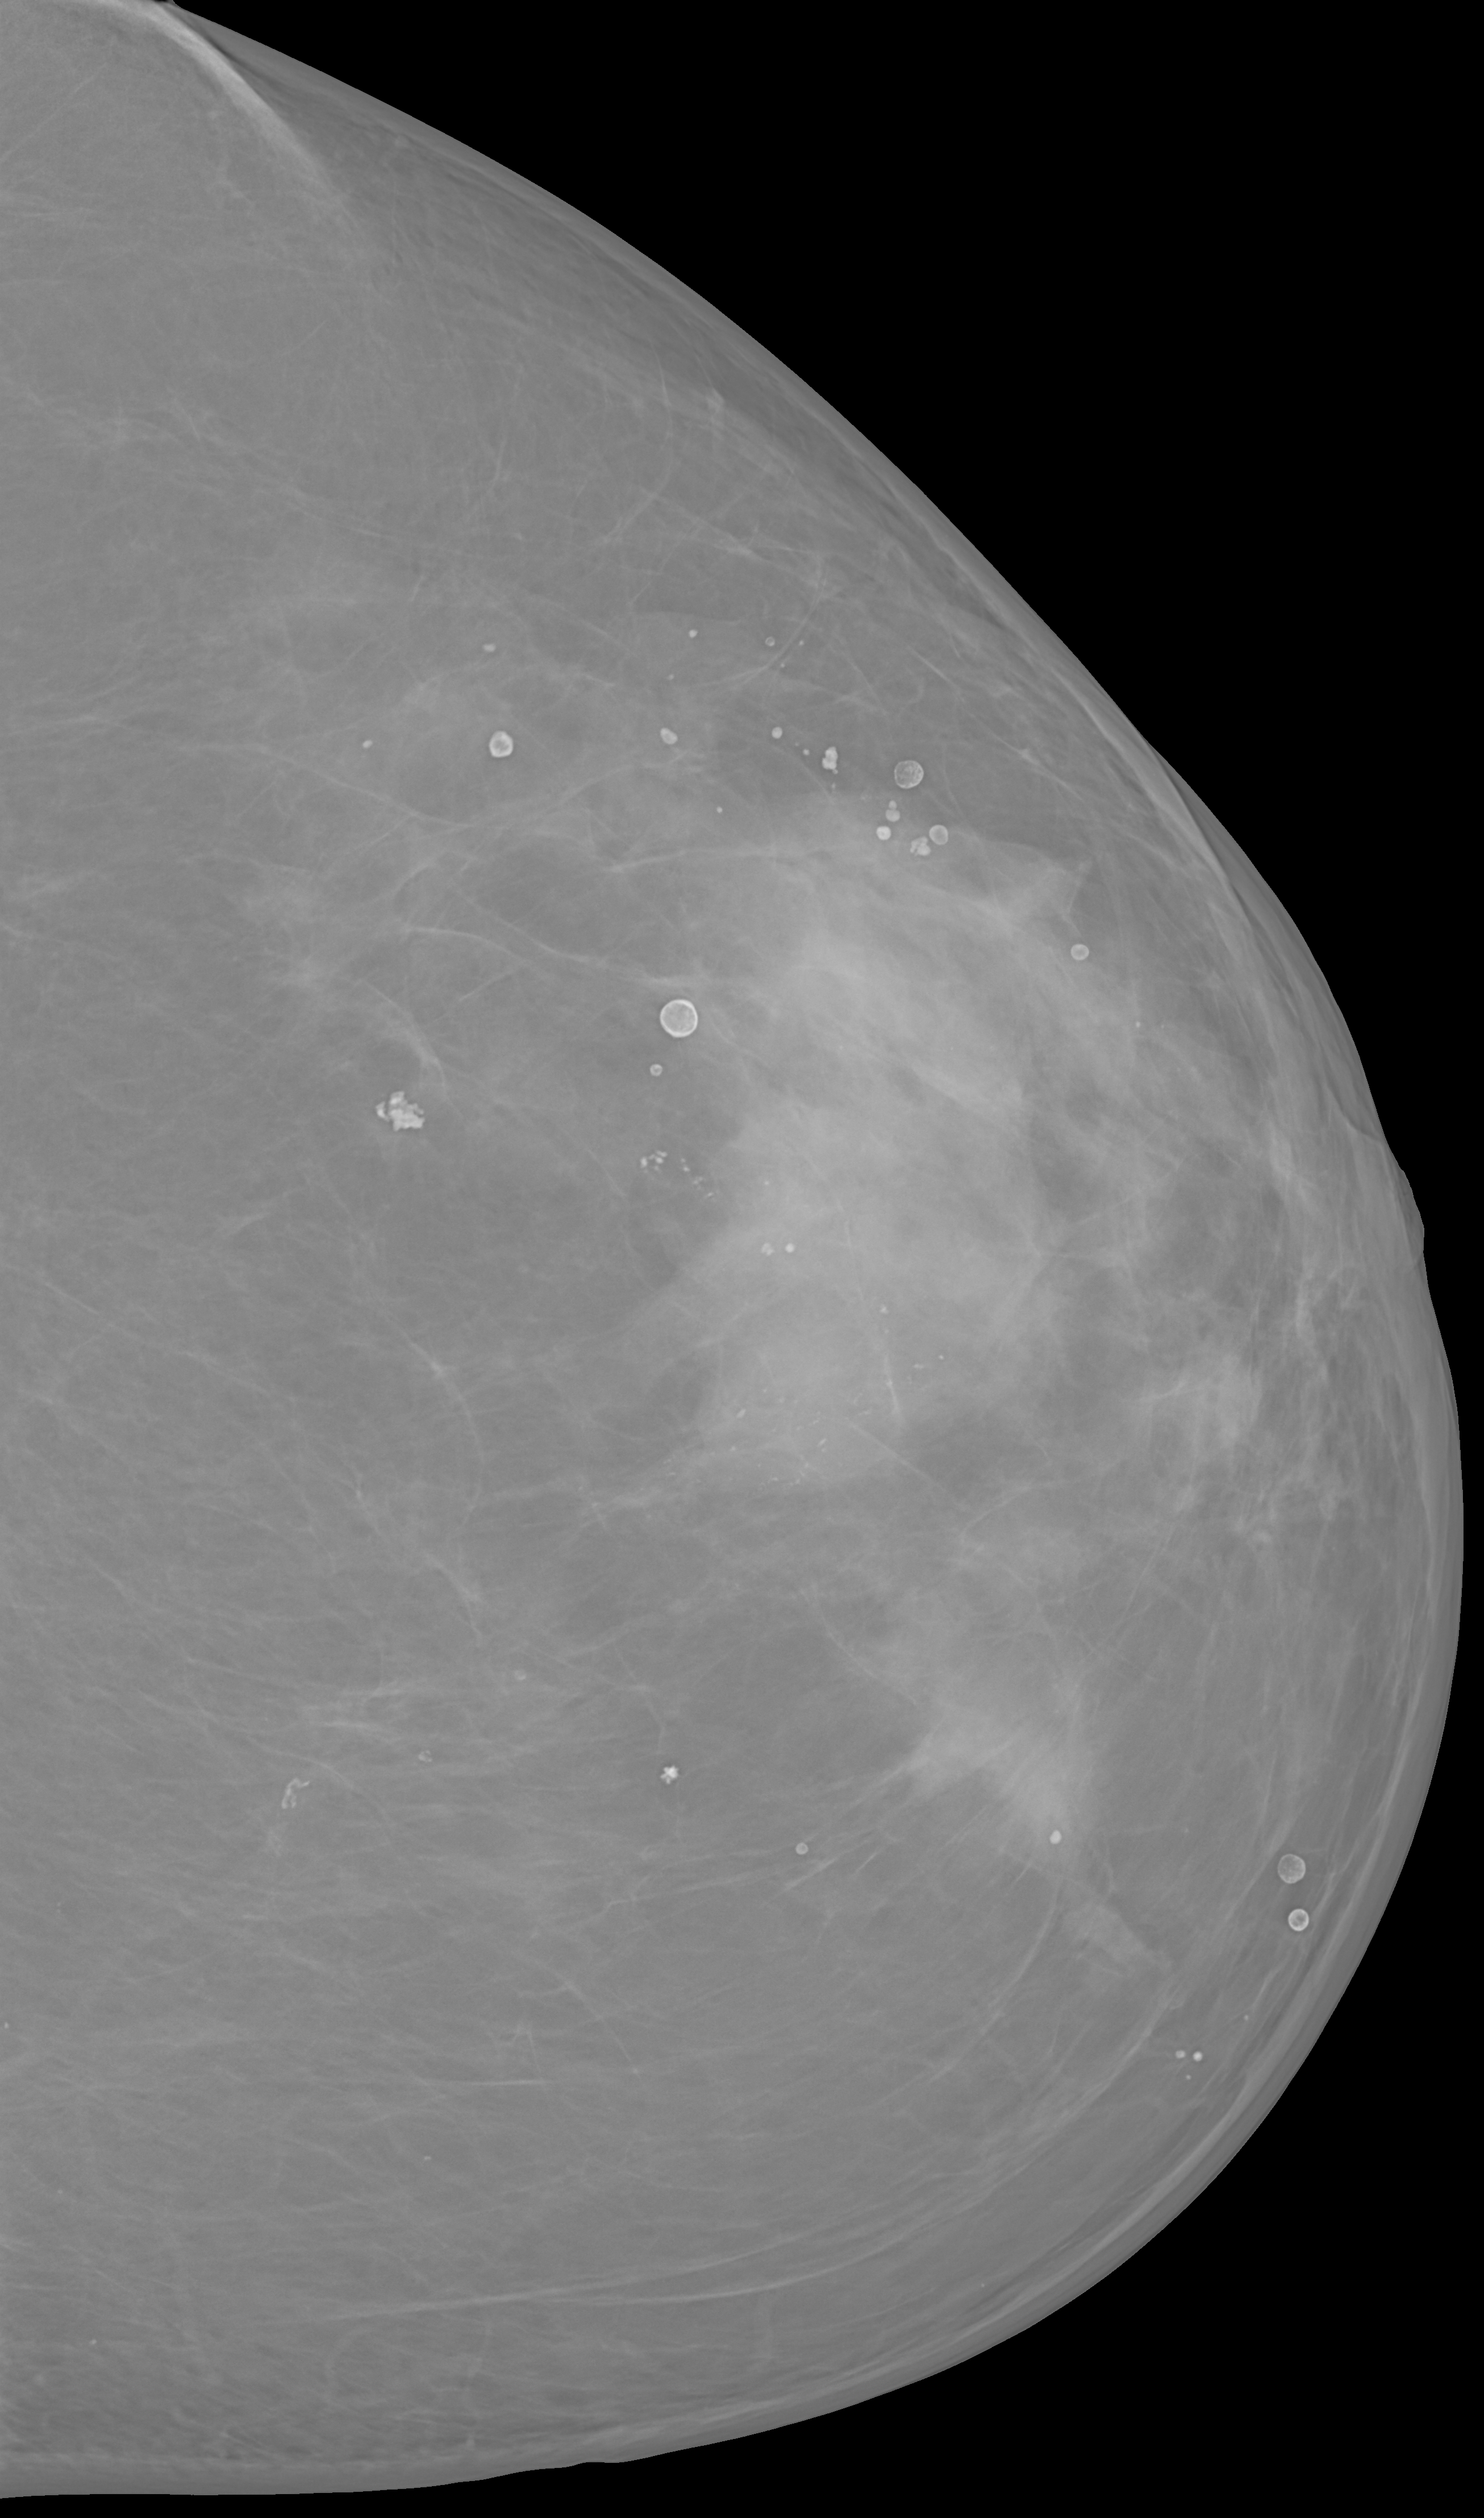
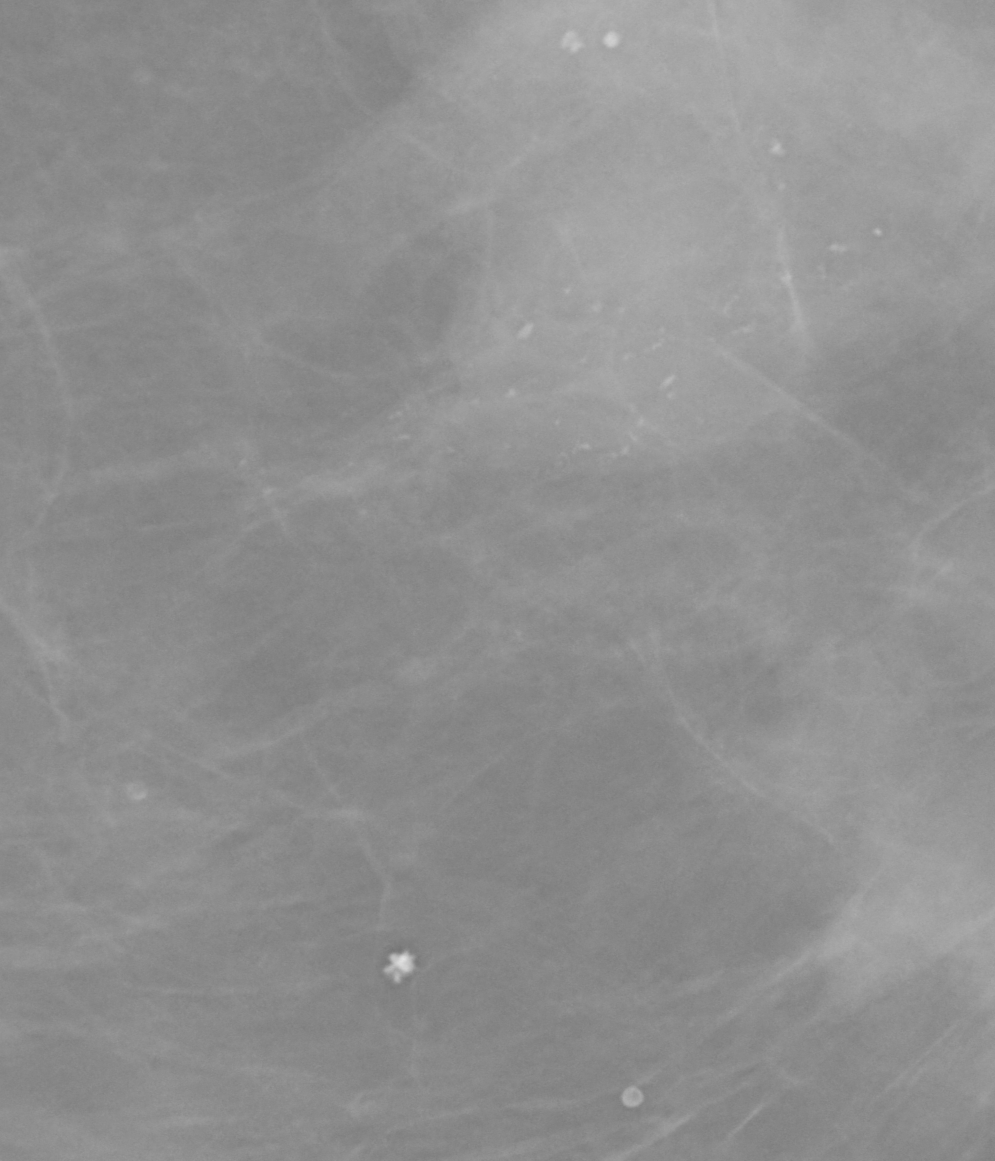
Craniocaudal (CC) view, left breast, digital mammogram.
Mammography unit: Philips.
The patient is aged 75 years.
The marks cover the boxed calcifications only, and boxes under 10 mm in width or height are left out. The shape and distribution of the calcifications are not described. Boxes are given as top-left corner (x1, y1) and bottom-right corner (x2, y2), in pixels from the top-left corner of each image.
Calcifications are marked in image 1 (one box): {"x1": 570, "y1": 1349, "x2": 960, "y2": 1544}.
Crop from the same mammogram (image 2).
Within this crop (image 2) the box around the marked calcifications lies at {"x1": 224, "y1": 217, "x2": 911, "y2": 560}.